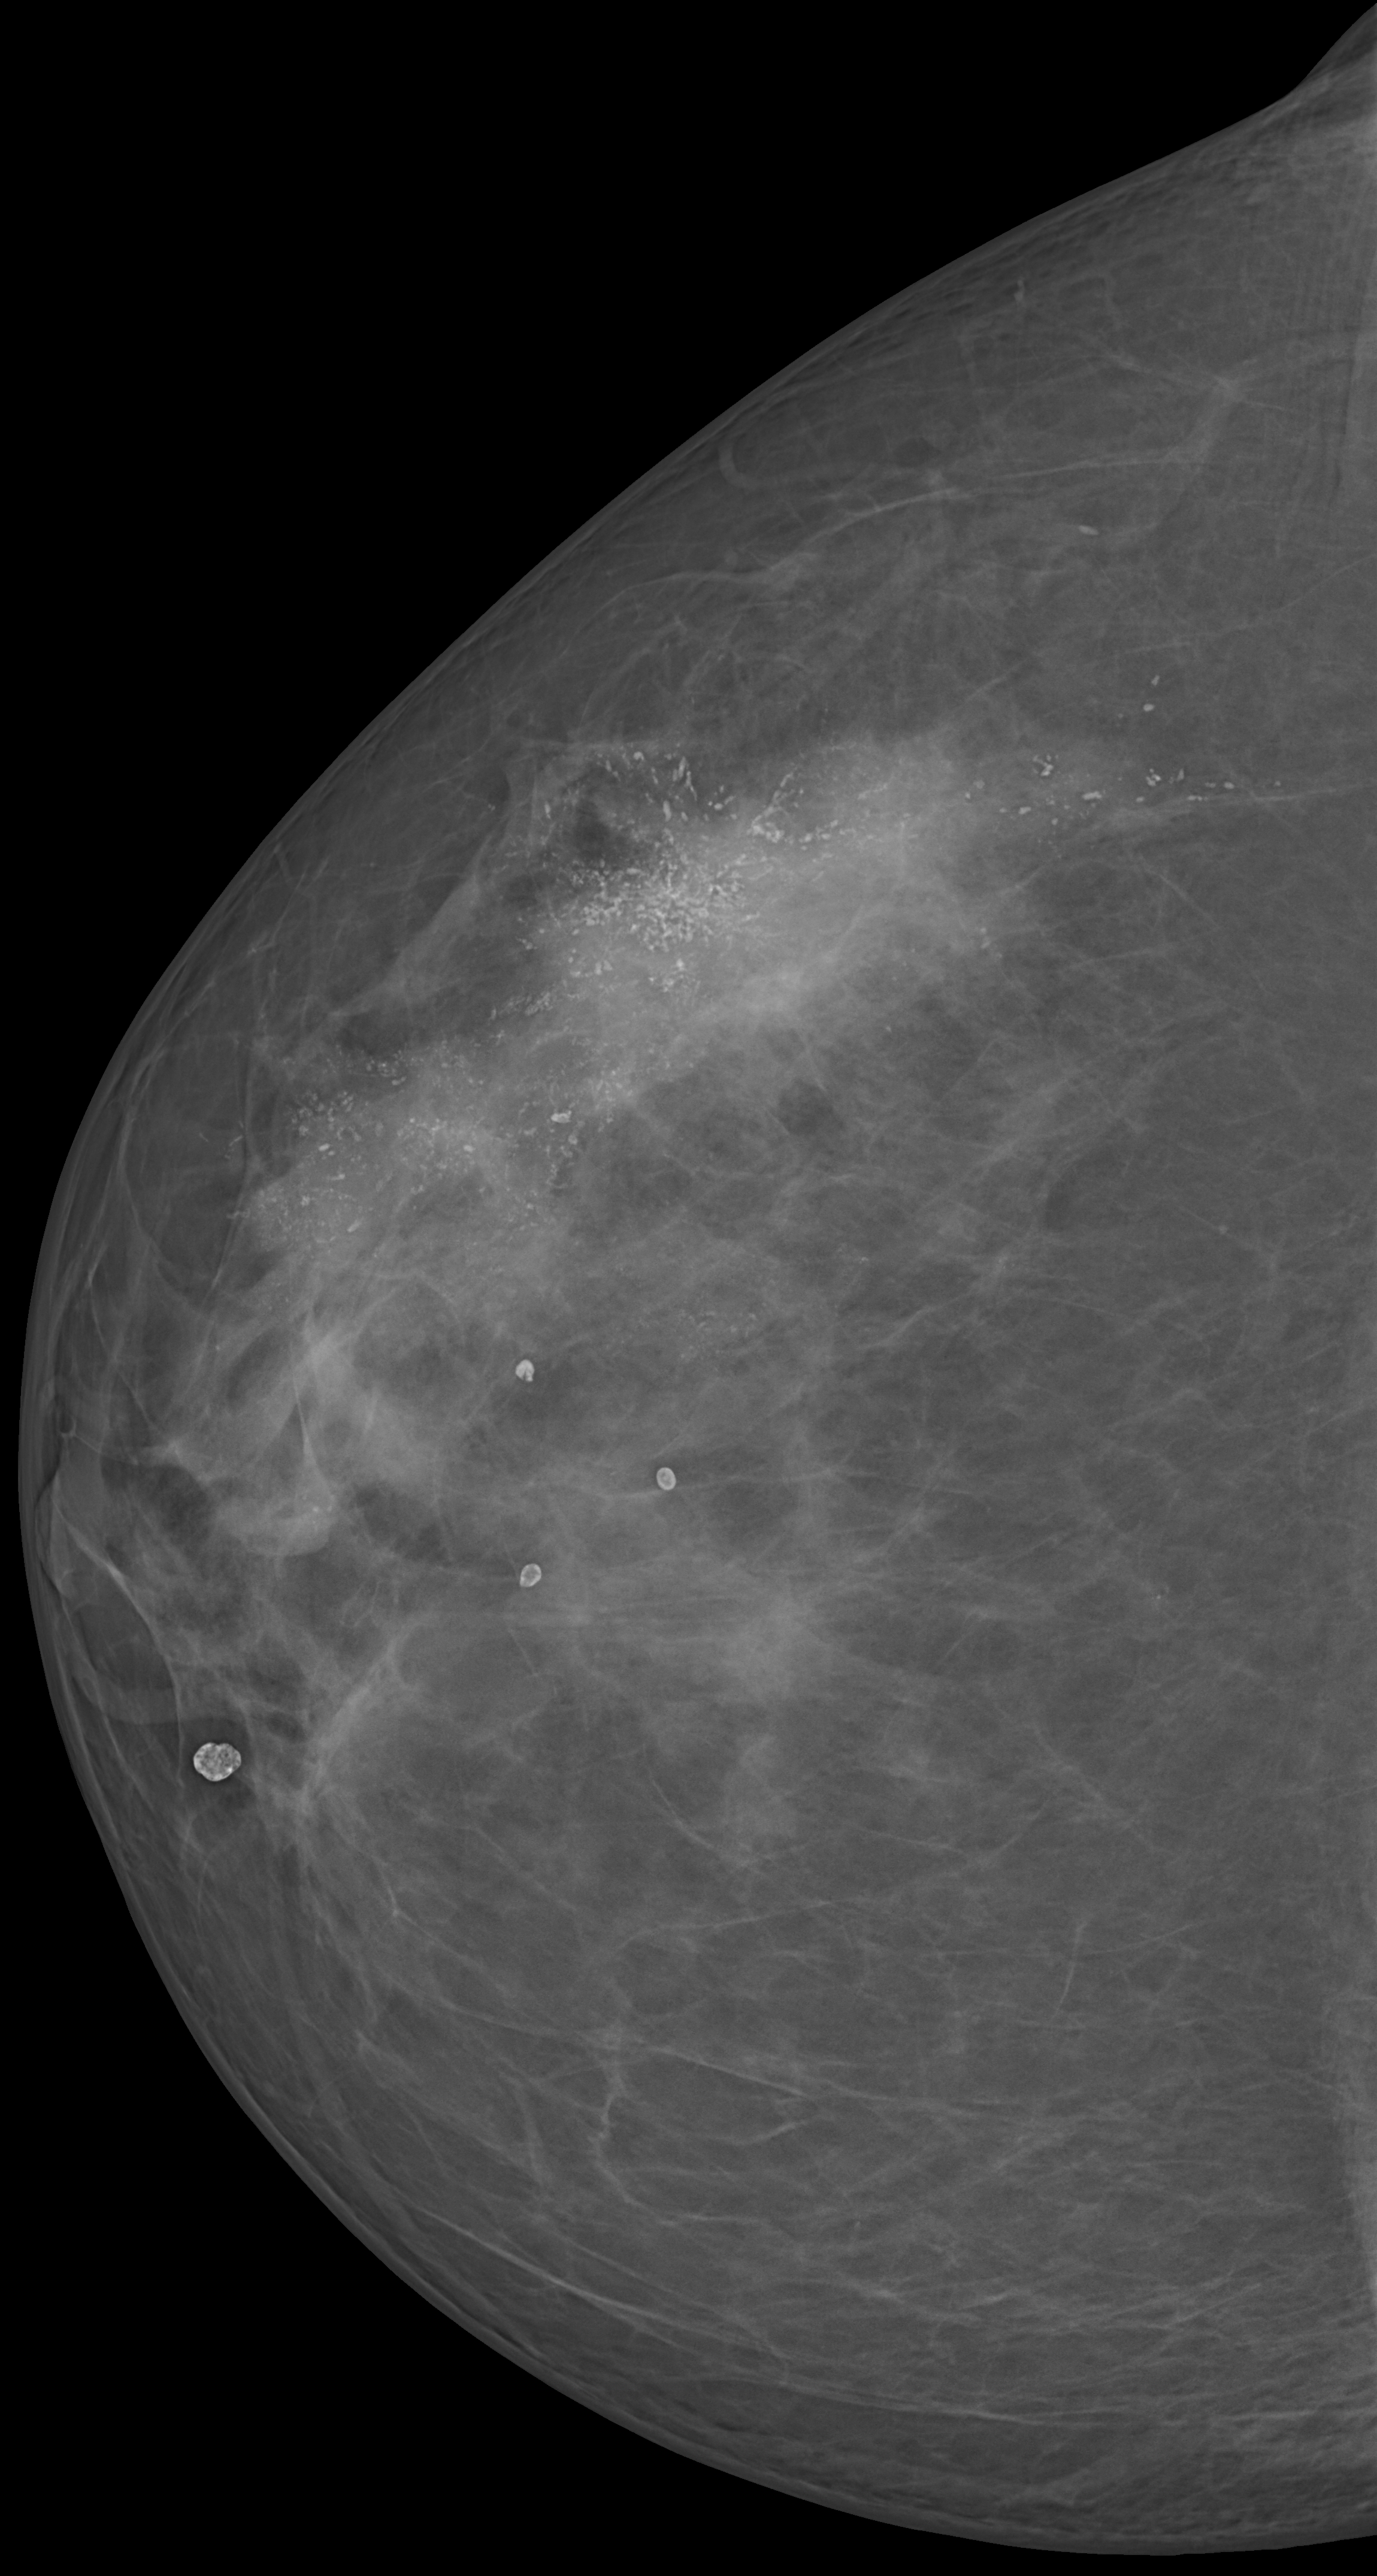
Craniocaudal view, right breast, digital mammogram.
Mammography unit: Philips.
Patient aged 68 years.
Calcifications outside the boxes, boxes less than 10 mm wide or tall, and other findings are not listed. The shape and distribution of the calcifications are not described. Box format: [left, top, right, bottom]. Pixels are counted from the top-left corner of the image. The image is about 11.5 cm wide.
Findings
Marked: microcalcifications, at [185, 653, 1297, 1569].
Size of the box: about 93 x 76 mm (width x height).